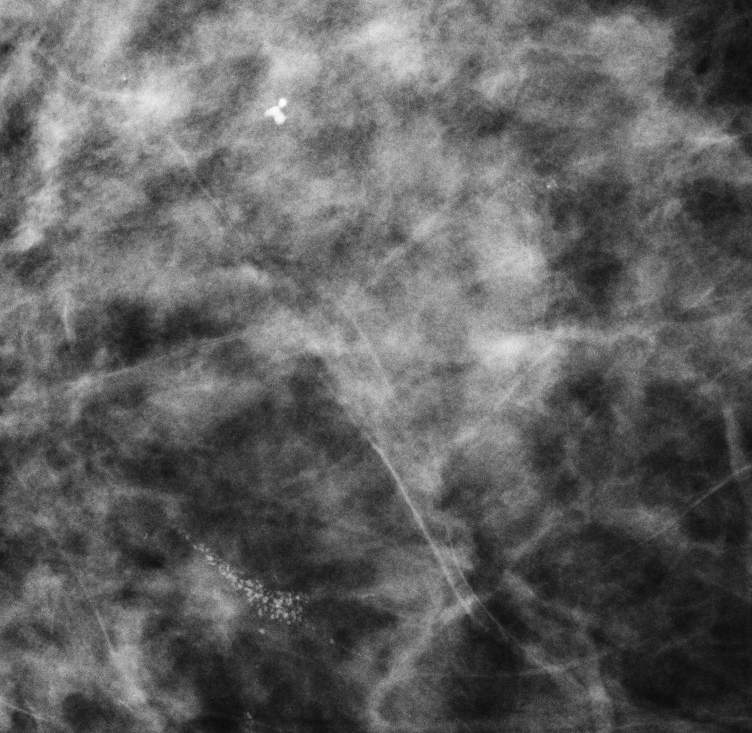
This image is cropped from a mammogram.
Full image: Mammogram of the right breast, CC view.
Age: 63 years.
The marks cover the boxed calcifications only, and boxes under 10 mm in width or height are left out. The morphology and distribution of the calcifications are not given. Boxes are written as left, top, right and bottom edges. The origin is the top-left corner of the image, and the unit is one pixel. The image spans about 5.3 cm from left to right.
Microcalcifications are marked (one box): (left=123, top=501, right=355, bottom=675).
The box measures about 16 x 12 mm (width x height).